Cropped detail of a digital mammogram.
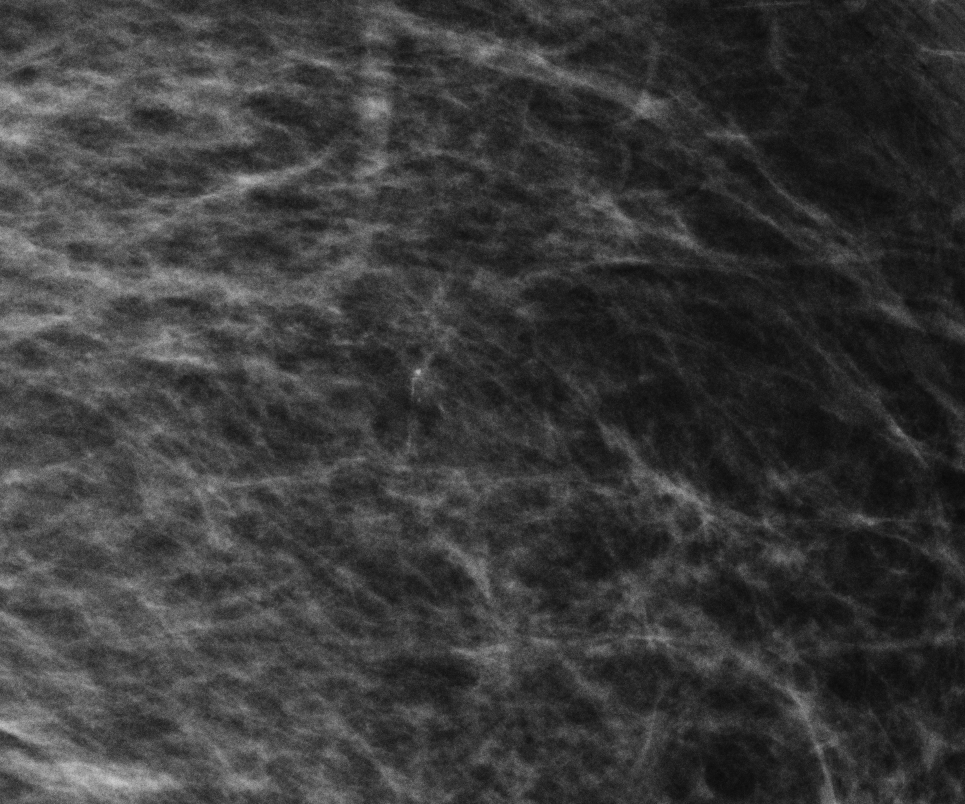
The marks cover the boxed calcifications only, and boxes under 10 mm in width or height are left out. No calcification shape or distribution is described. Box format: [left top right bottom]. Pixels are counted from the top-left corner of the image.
Marked calcifications: [336 311 538 469]